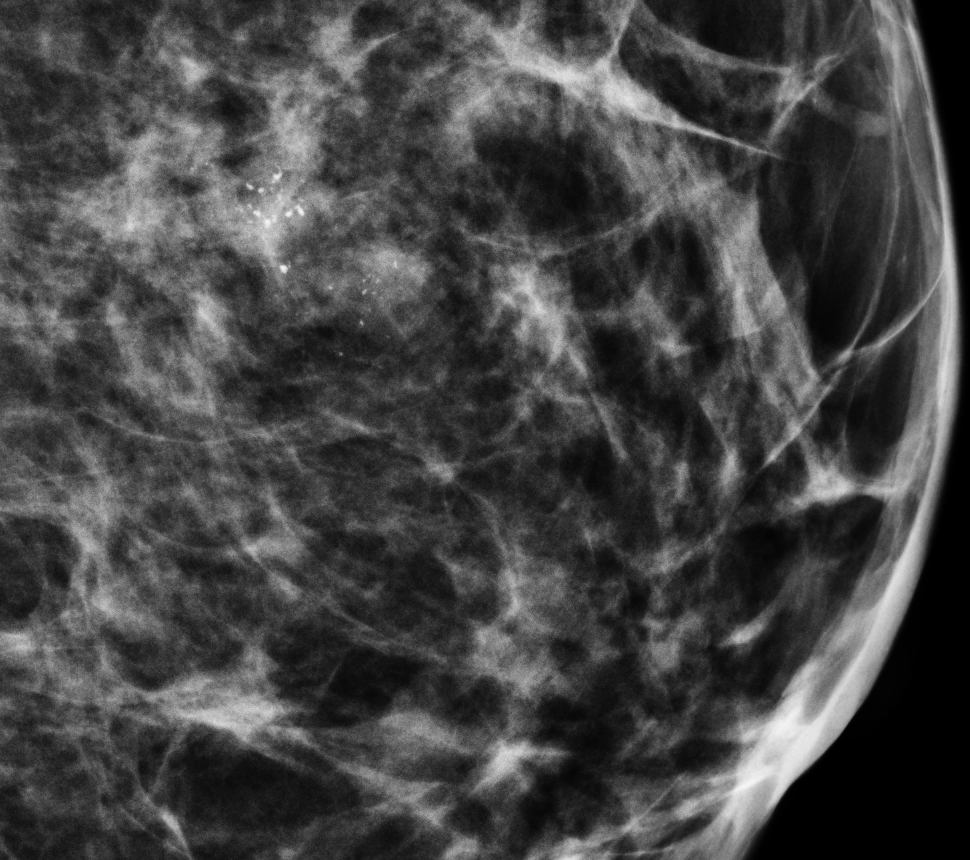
Part of a mammogram, cropped from the full view.
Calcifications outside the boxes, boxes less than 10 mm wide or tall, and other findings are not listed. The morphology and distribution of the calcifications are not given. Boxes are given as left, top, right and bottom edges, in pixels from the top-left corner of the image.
Microcalcifications are marked (one box): {"left": 204, "top": 112, "right": 457, "bottom": 365}.